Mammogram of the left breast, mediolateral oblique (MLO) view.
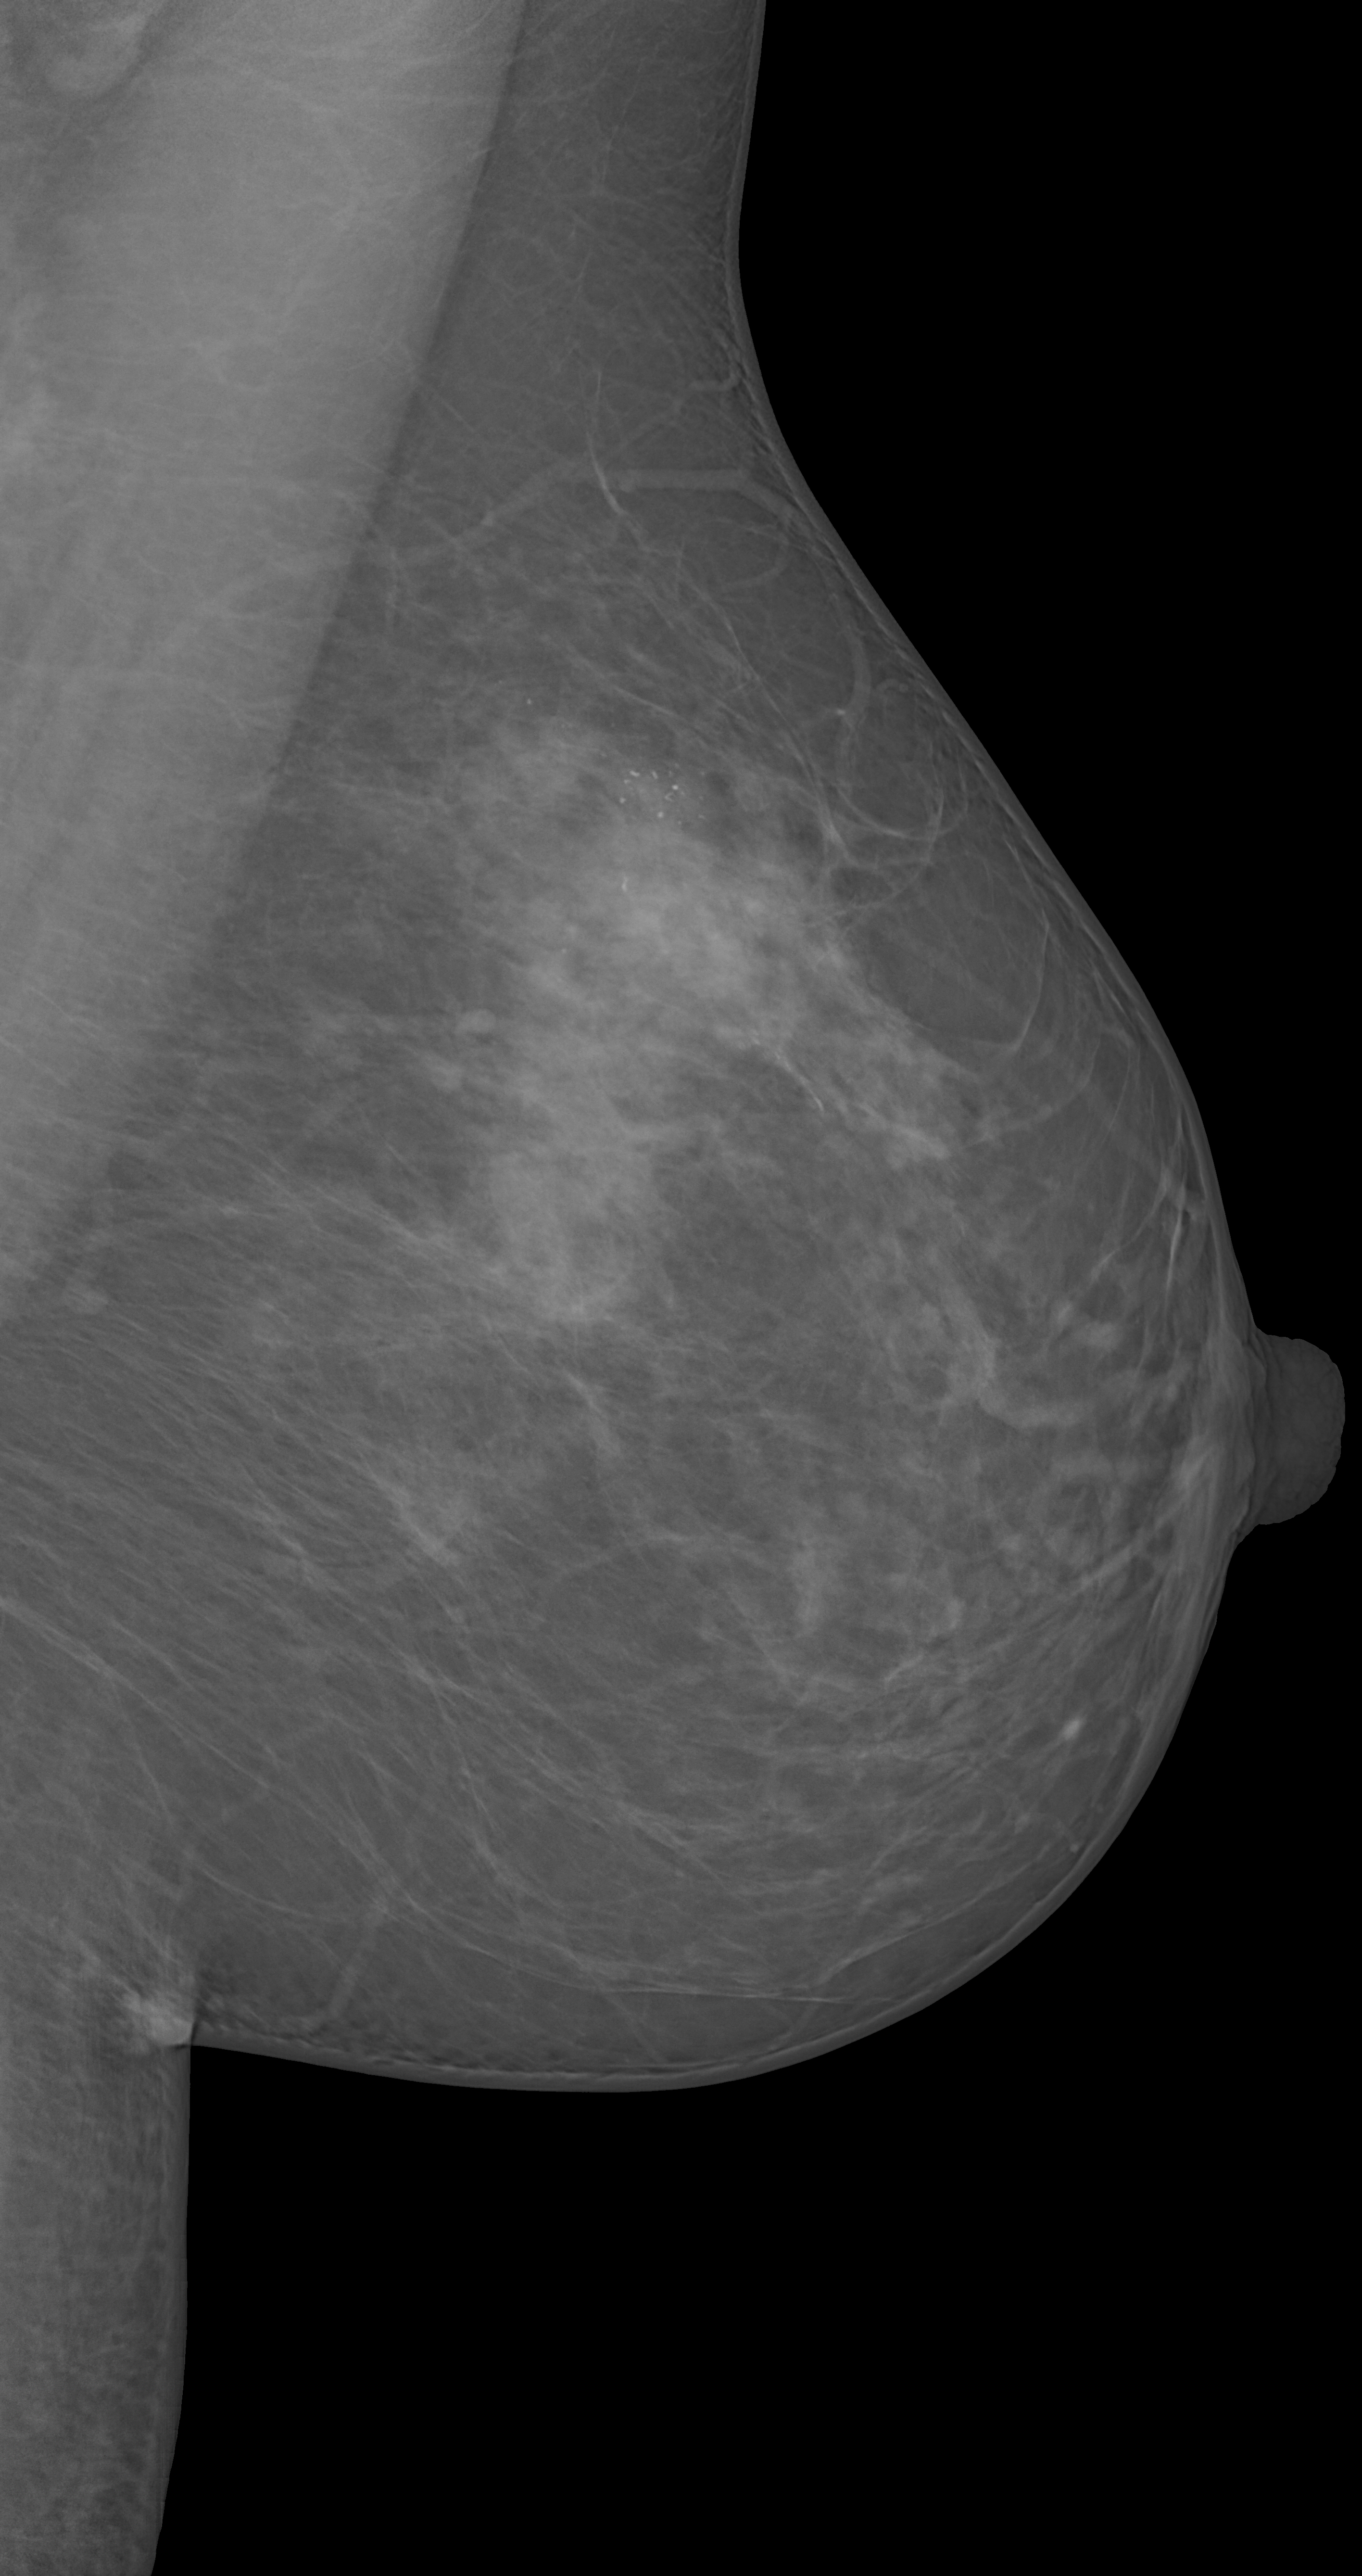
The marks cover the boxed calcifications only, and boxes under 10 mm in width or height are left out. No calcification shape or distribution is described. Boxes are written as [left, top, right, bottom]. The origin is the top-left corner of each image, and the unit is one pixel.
Marked microcalcifications in image 1: [540, 703, 712, 905]
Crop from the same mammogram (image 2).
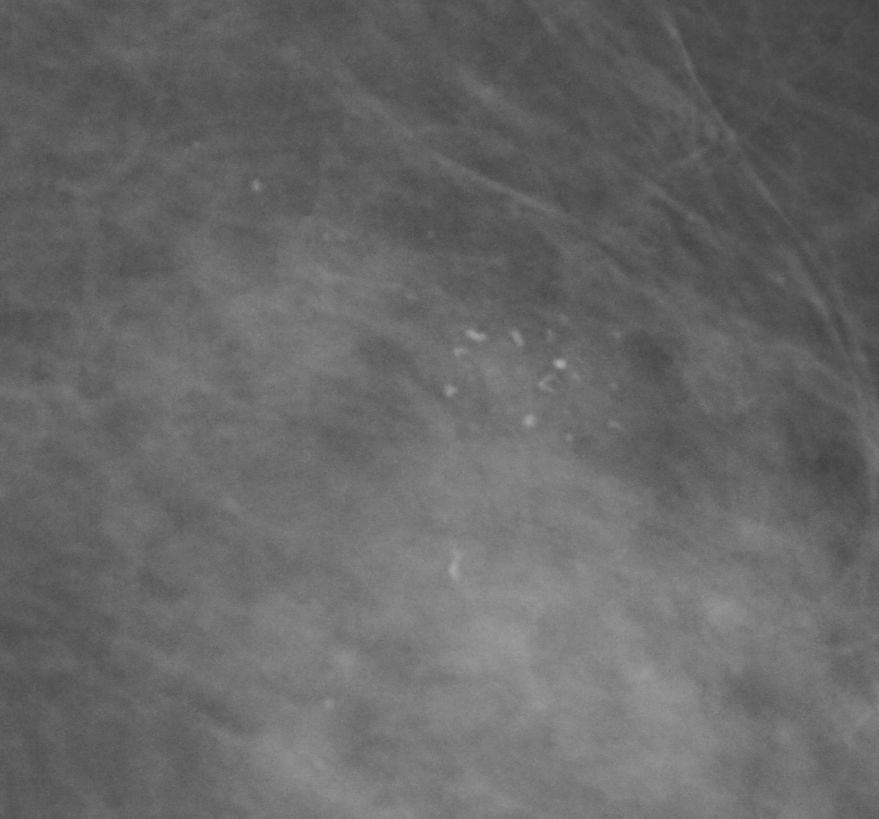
Marked microcalcifications in image 2: [279, 189, 637, 609]